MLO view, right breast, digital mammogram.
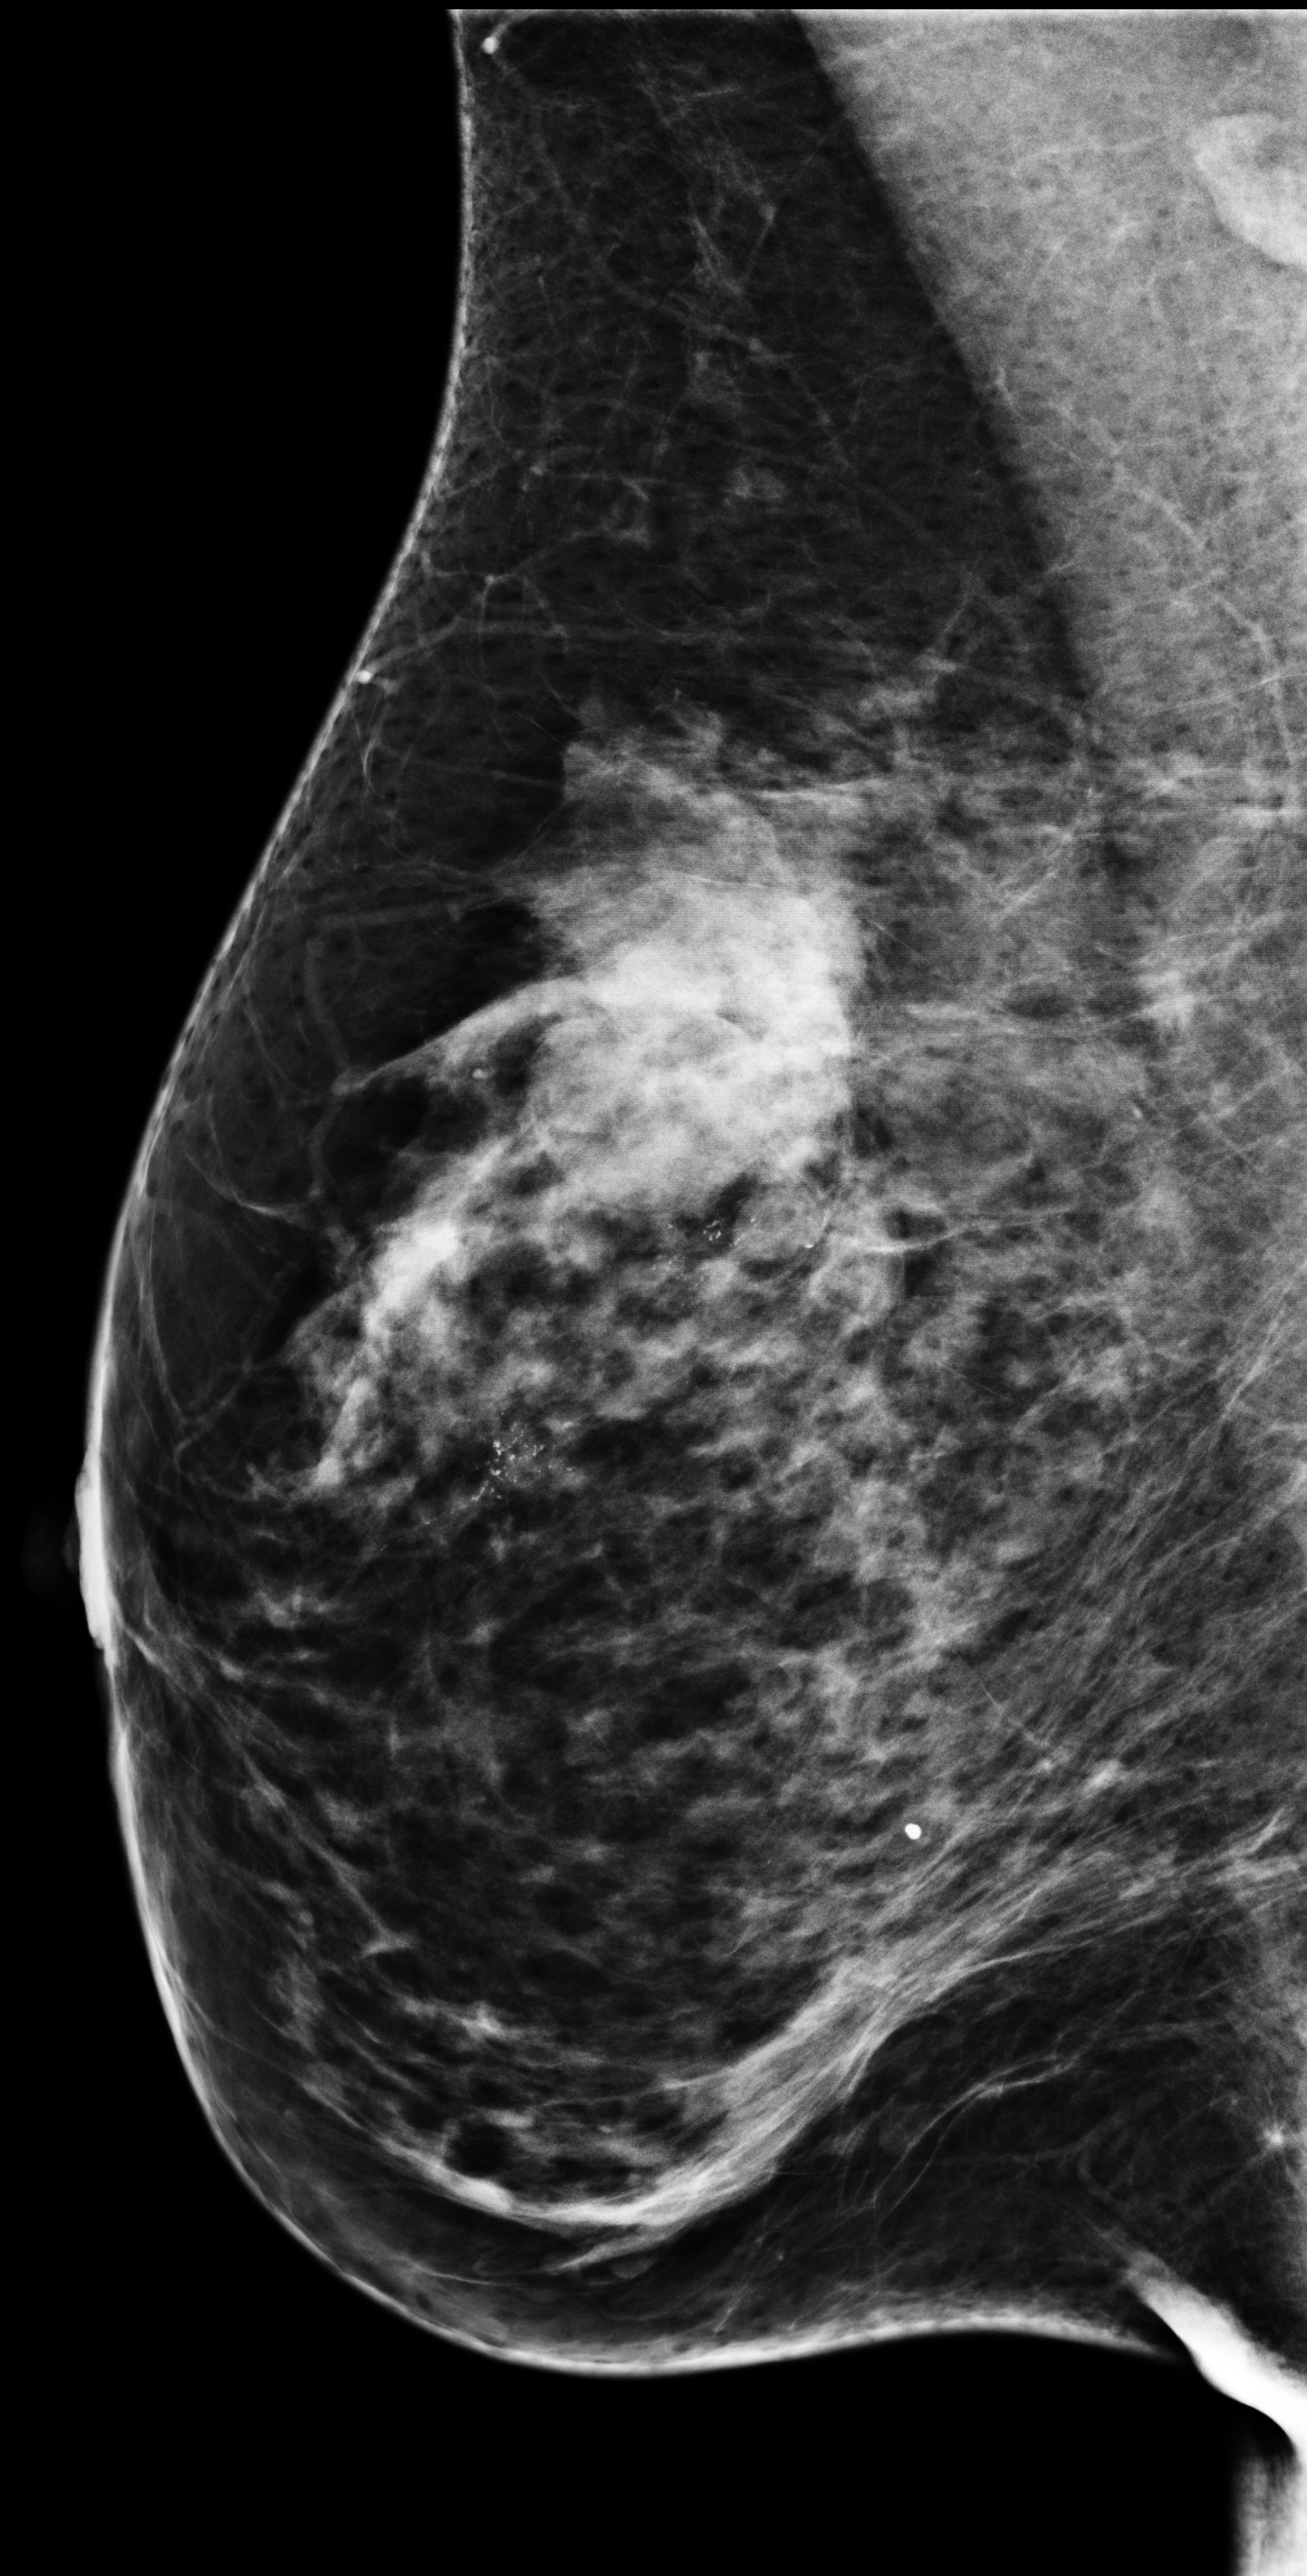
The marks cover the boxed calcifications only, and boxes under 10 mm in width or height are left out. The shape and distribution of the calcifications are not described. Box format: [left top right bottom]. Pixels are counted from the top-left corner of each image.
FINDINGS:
Marked in image 1: microcalcifications, at [417 1372 606 1544] and [639 1171 774 1358].
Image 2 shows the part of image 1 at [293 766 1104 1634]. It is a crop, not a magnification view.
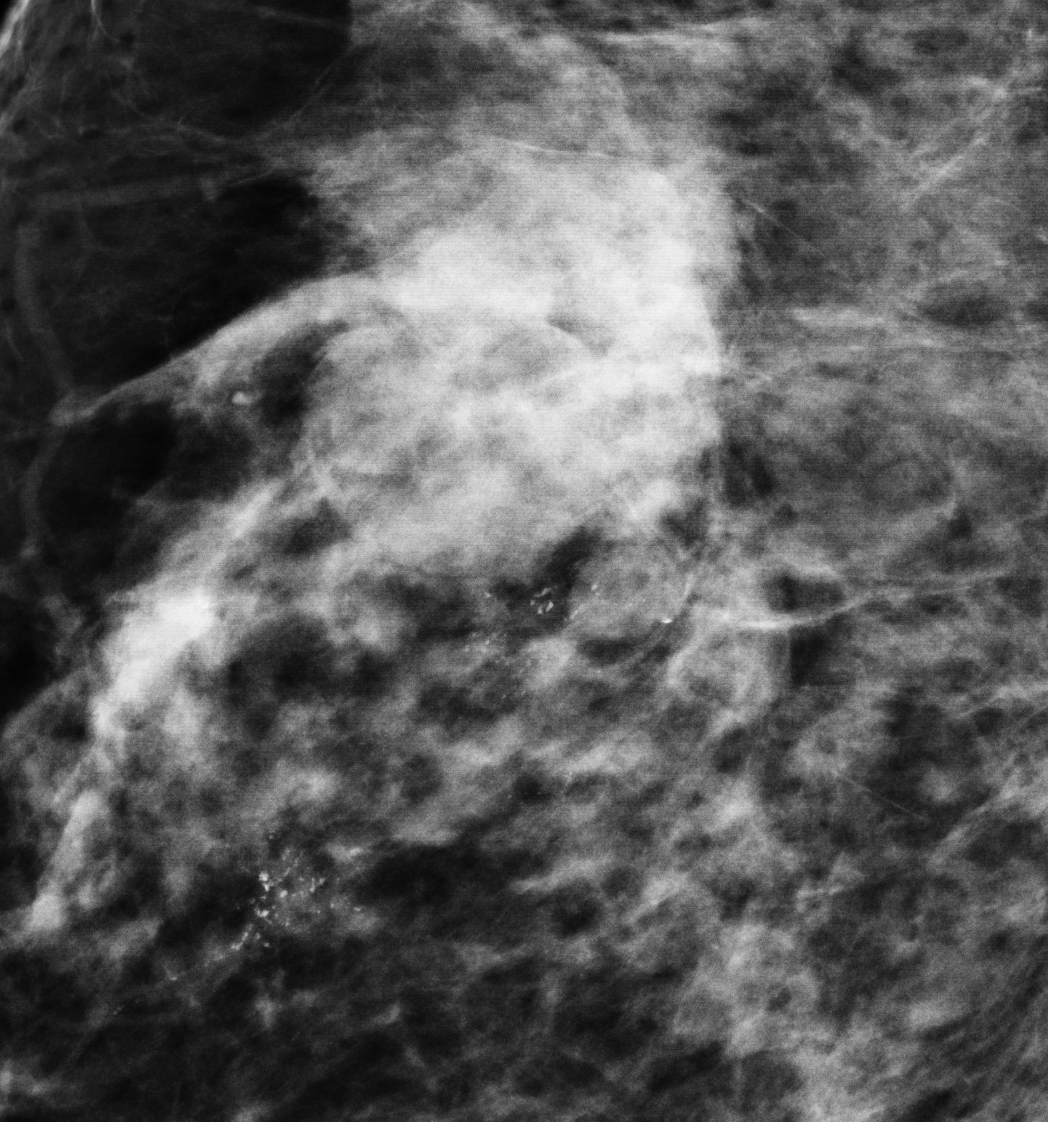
Microcalcifications are marked in image 2 (two boxes): [161 784 405 1006] and [447 524 622 766].